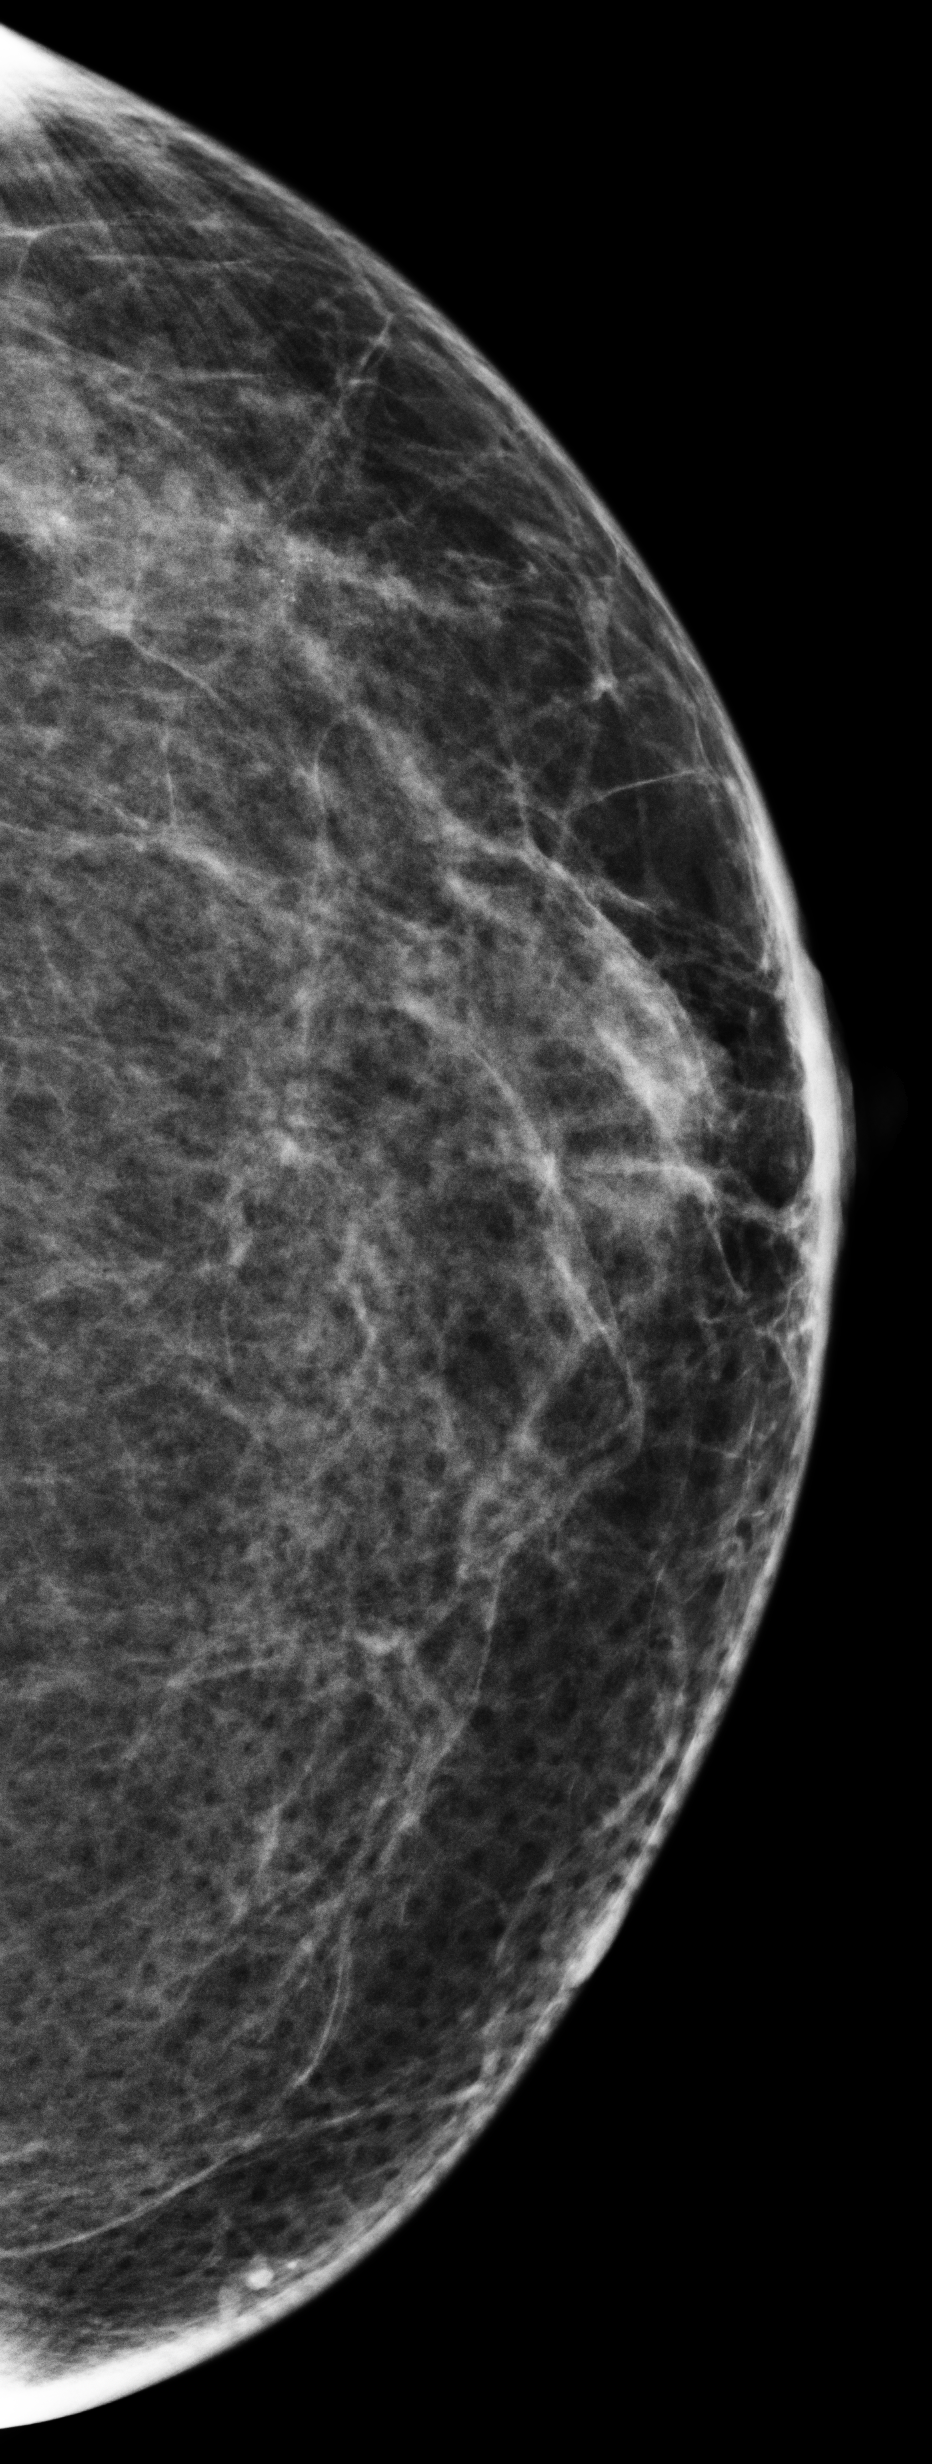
Left CC mammogram.
The image comes from a Hologic system.
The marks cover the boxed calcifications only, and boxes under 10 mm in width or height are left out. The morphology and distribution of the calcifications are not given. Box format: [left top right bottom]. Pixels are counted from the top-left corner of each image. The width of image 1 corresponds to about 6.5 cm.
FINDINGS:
Microcalcifications are marked in image 1 (one box): [50 441 345 621].
The box measures about 21 x 13 mm (width x height).
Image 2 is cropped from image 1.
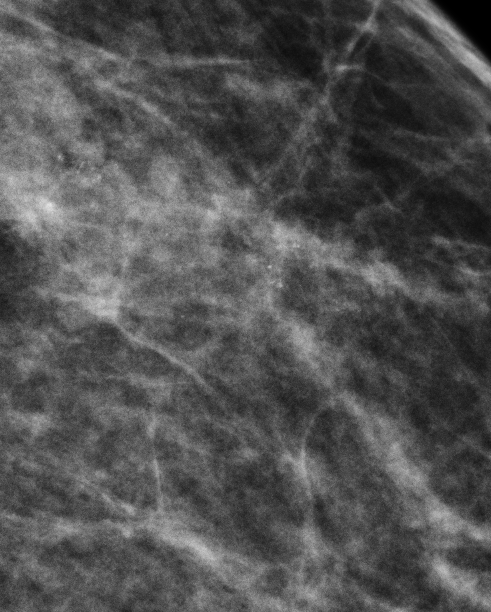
Within this crop (image 2) the box around the marked calcifications lies at [37 127 332 307].